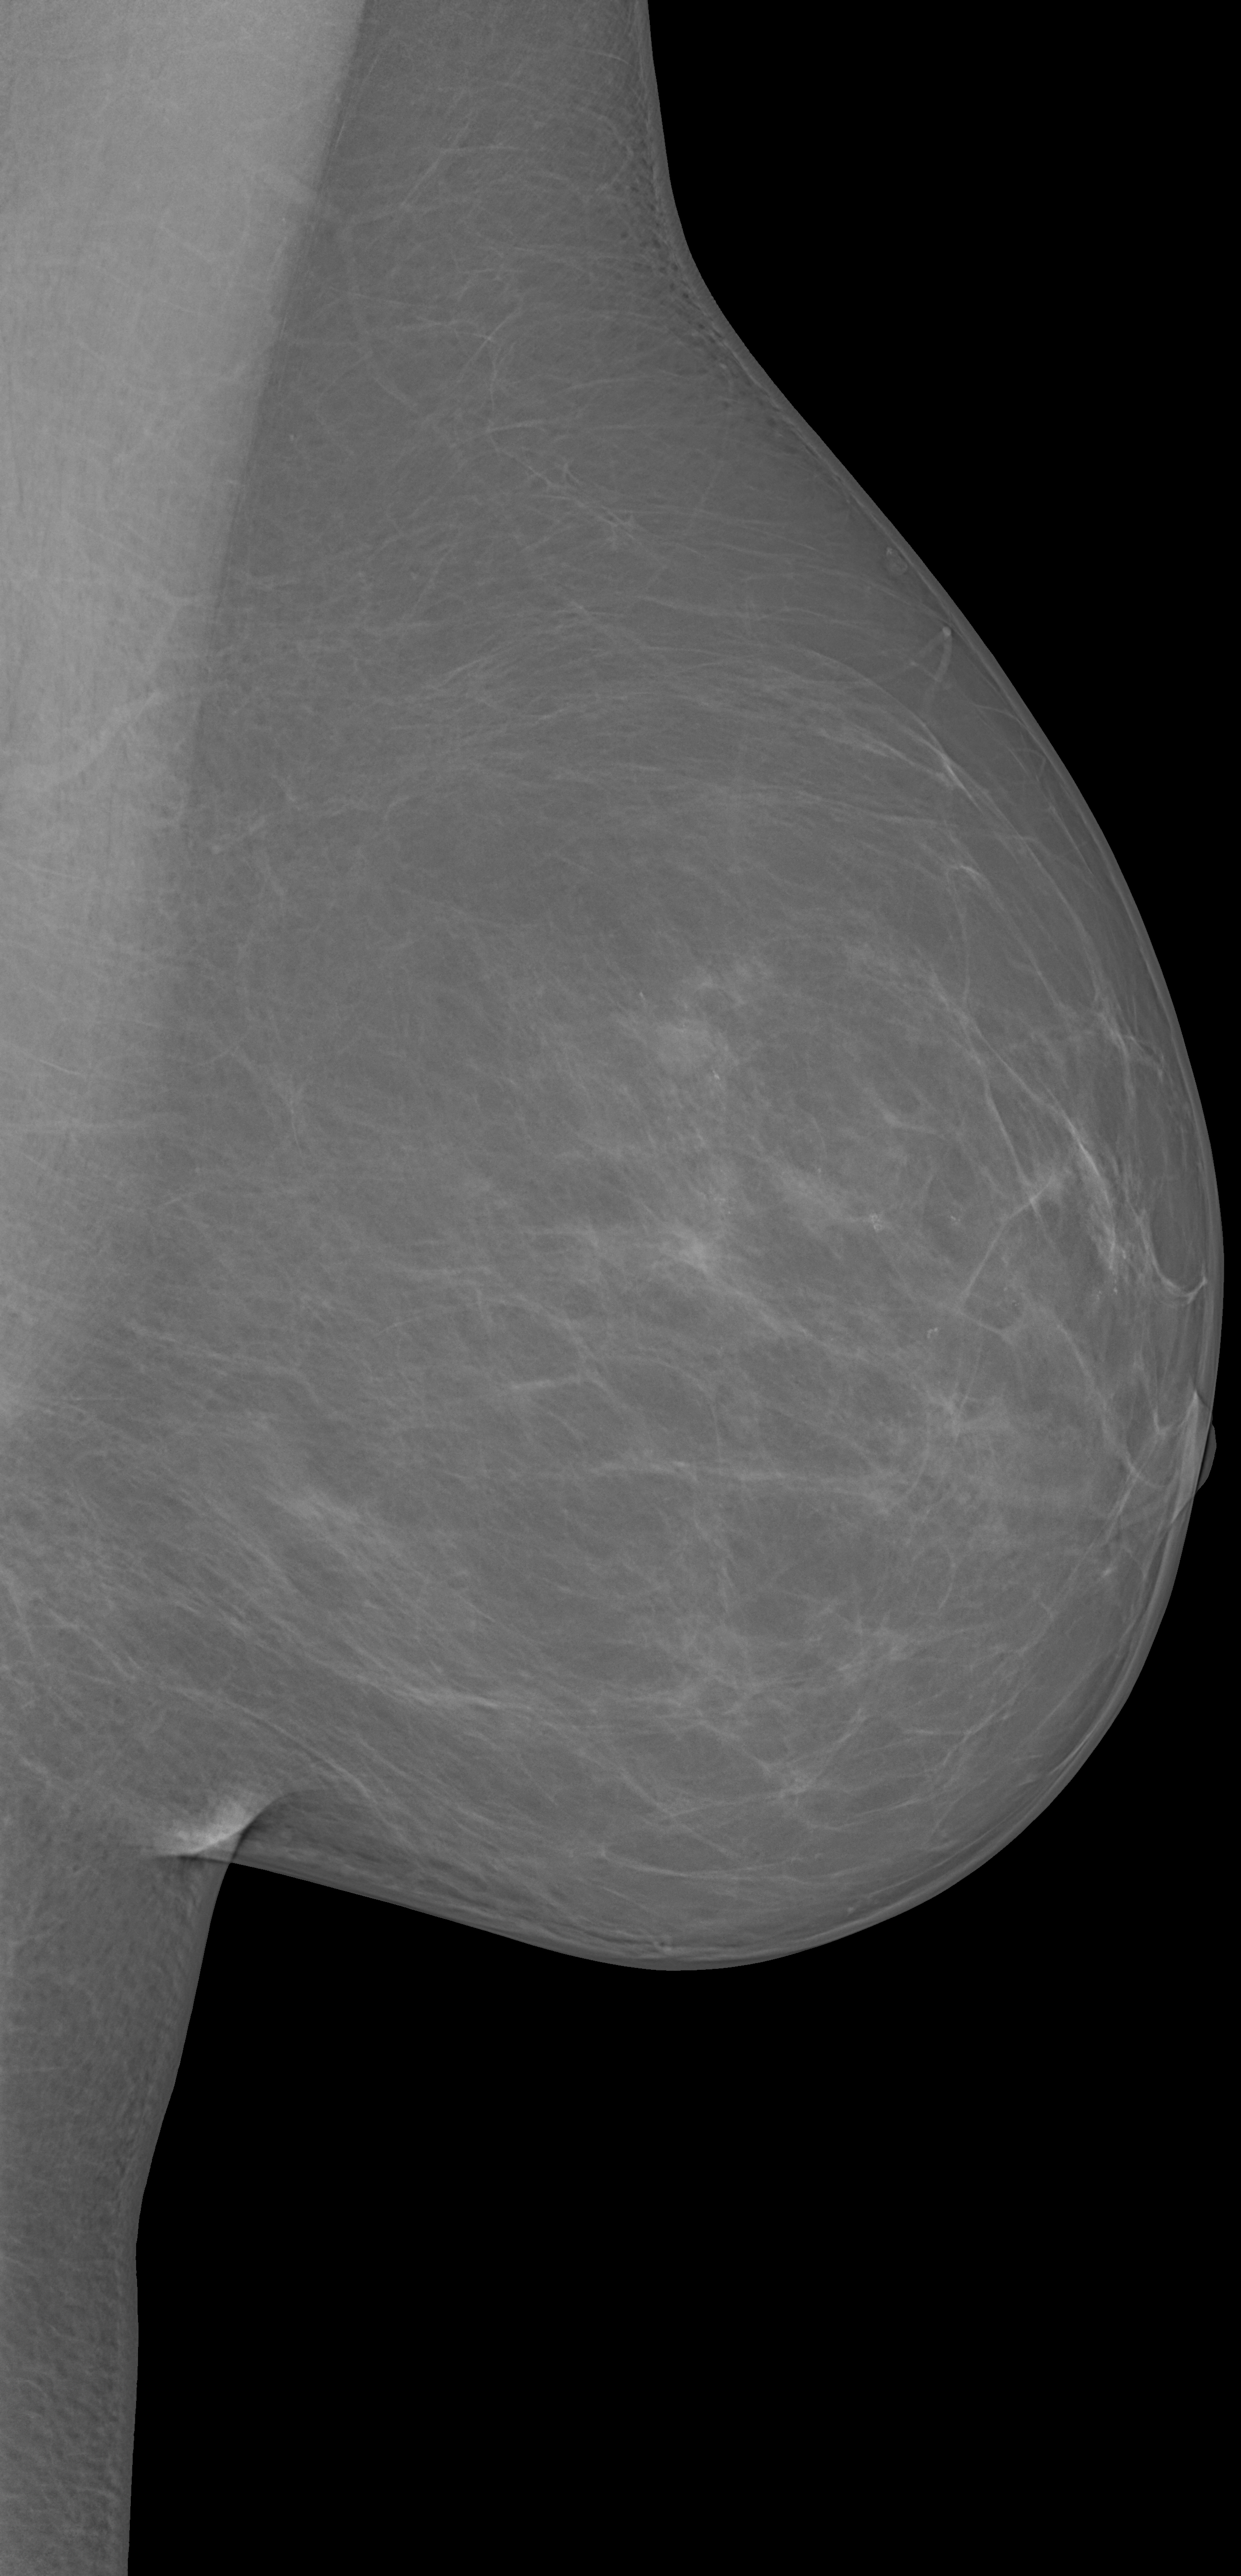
Mammogram of the left breast, mediolateral oblique view.
Acquired on a Philips unit.
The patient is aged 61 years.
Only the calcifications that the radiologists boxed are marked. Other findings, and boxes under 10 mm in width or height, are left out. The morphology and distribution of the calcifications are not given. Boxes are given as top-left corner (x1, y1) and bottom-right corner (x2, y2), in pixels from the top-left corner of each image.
In image 1, one box marks microcalcifications, at {"x1": 622, "y1": 975, "x2": 793, "y2": 1250}.
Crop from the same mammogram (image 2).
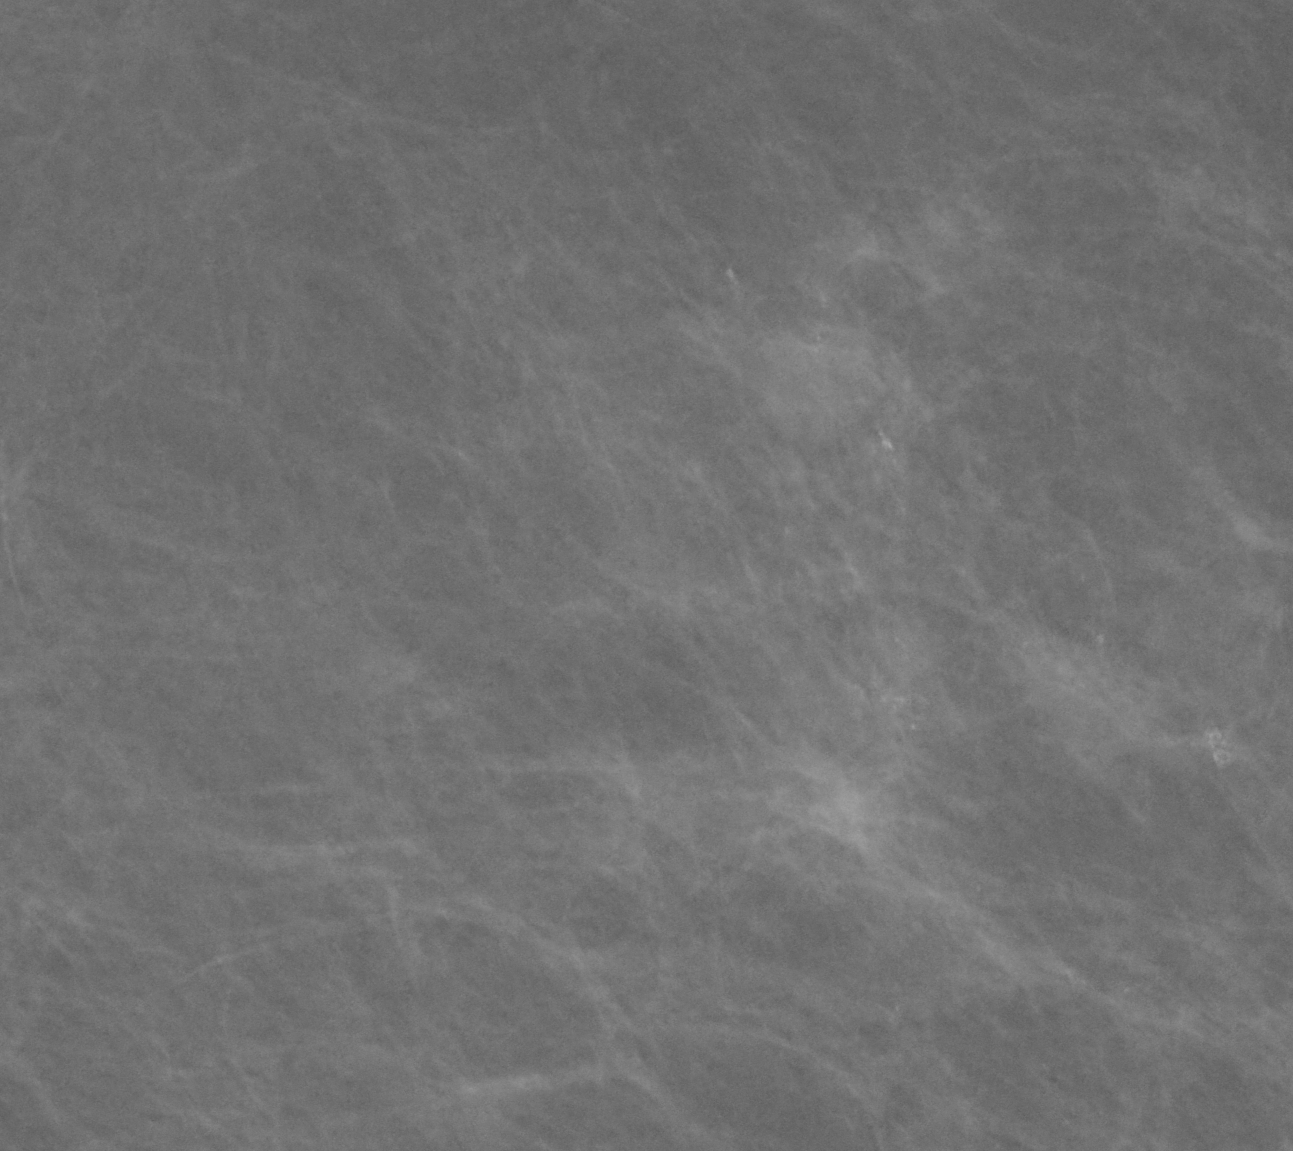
Microcalcifications are marked in image 2 (one box): {"x1": 691, "y1": 232, "x2": 1046, "y2": 805}.